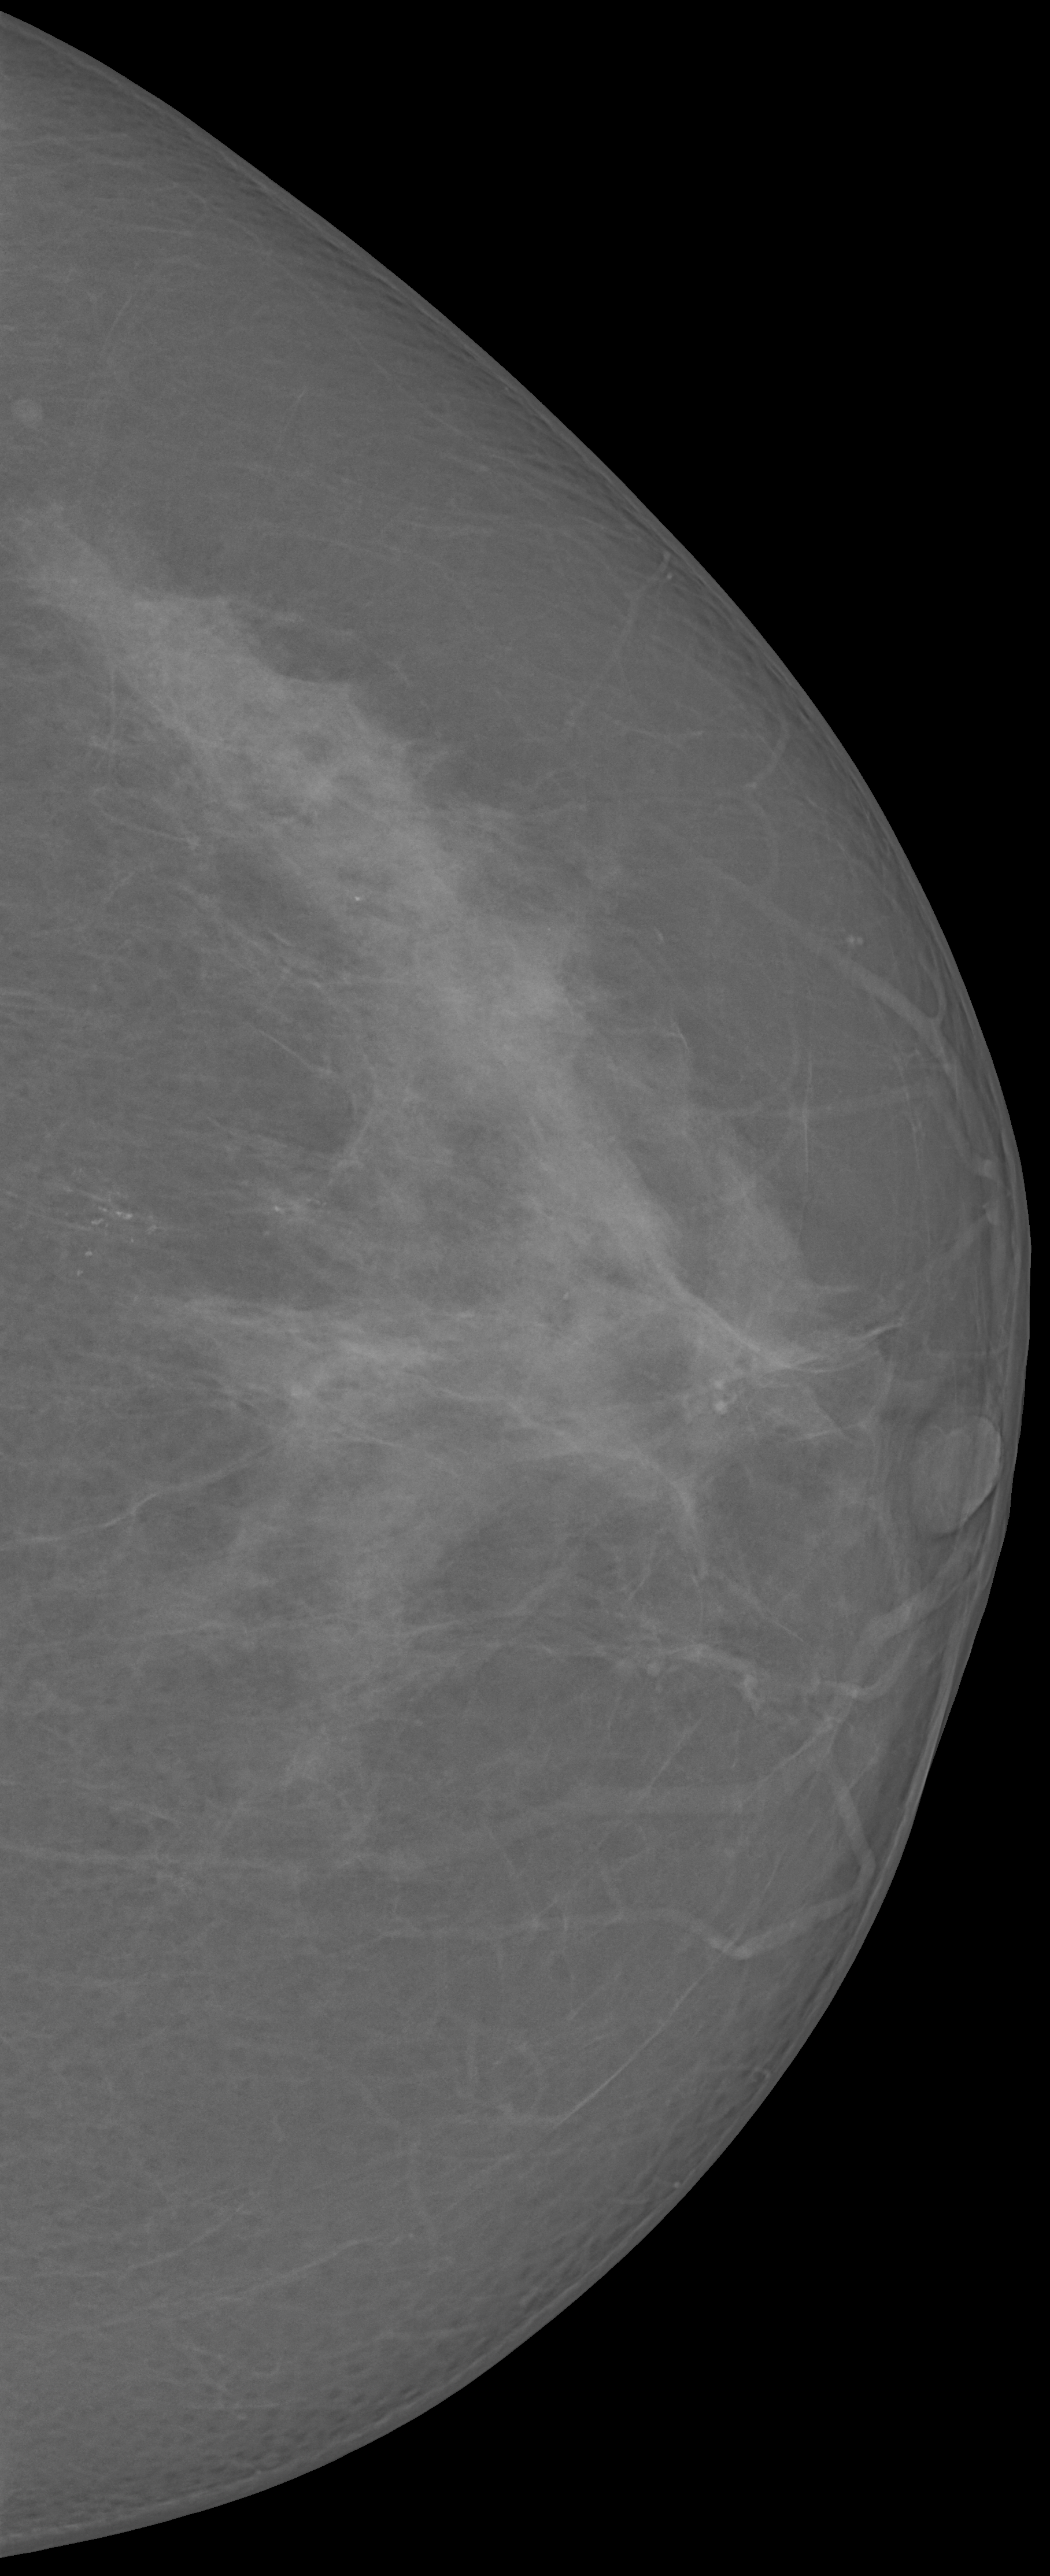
Digital mammography, left breast, CC projection.
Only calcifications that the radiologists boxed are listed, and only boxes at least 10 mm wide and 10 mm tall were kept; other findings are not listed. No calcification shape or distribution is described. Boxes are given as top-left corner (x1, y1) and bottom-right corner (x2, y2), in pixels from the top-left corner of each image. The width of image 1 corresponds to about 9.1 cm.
Marked in image 1: calcifications, at {"x1": 10, "y1": 1137, "x2": 361, "y2": 1280}.
Size of the box: about 30 x 12 mm (width x height).
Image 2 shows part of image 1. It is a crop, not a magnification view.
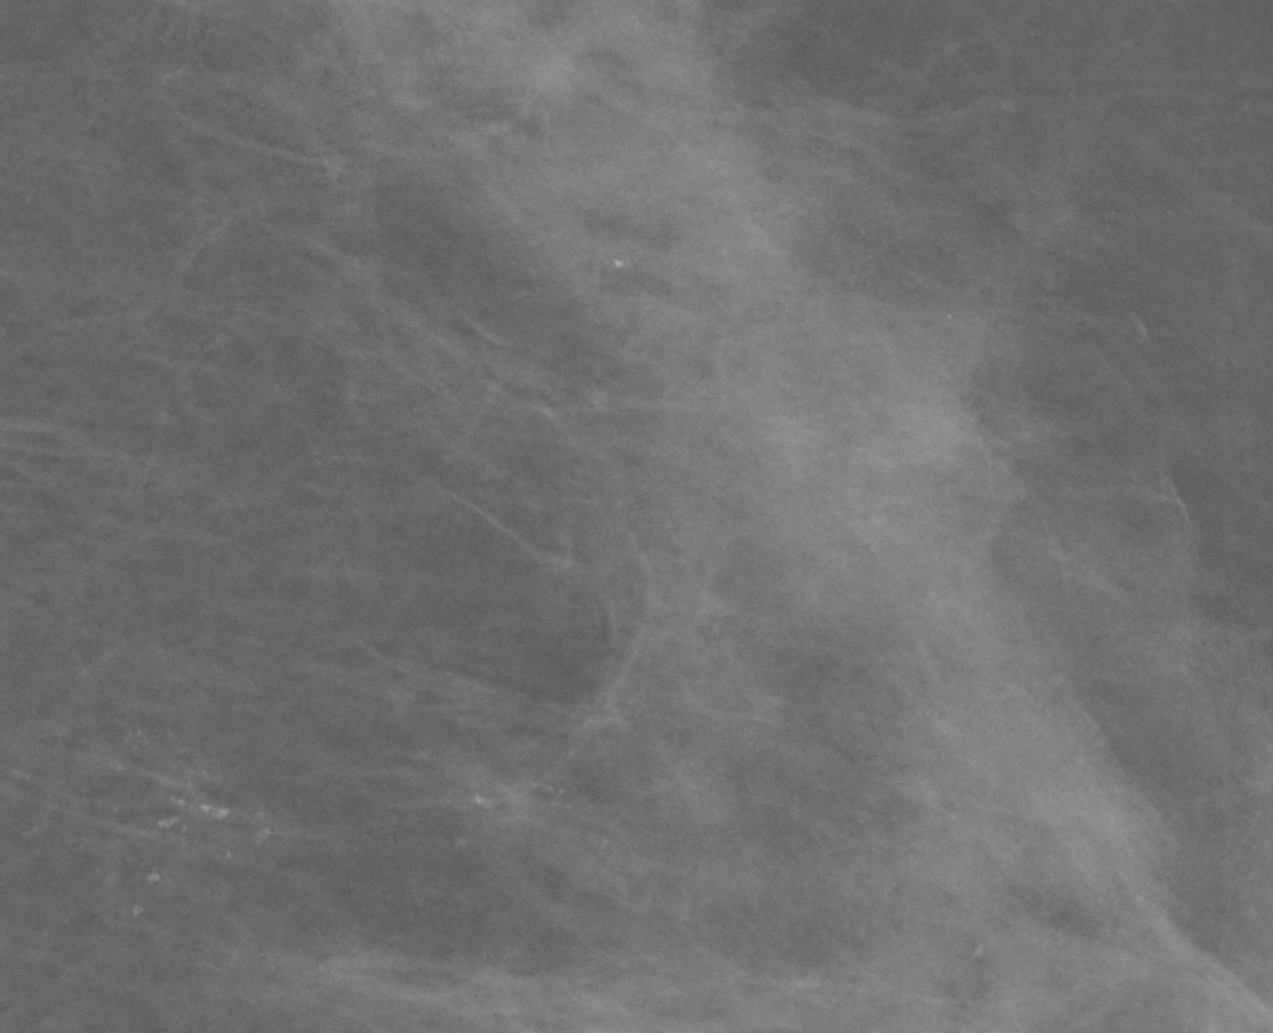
In image 2, the box around the marked calcifications lies at {"x1": 17, "y1": 676, "x2": 624, "y2": 924}.